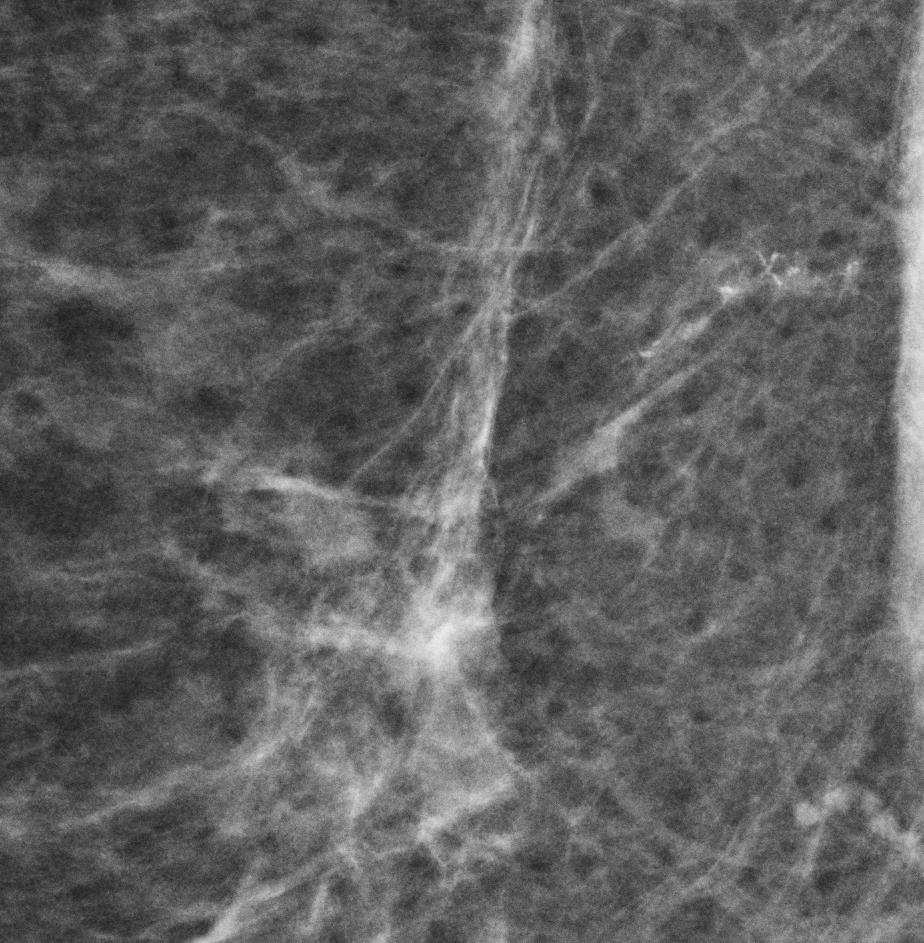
This image is cropped from a mammogram.
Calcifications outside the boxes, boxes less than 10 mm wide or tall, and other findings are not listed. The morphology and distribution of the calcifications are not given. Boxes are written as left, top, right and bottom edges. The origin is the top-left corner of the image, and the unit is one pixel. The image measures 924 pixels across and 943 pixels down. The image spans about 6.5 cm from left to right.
The radiologists marked calcifications: (left=608, top=226, right=886, bottom=384).
The box measures about 19 x 11 mm (width x height).